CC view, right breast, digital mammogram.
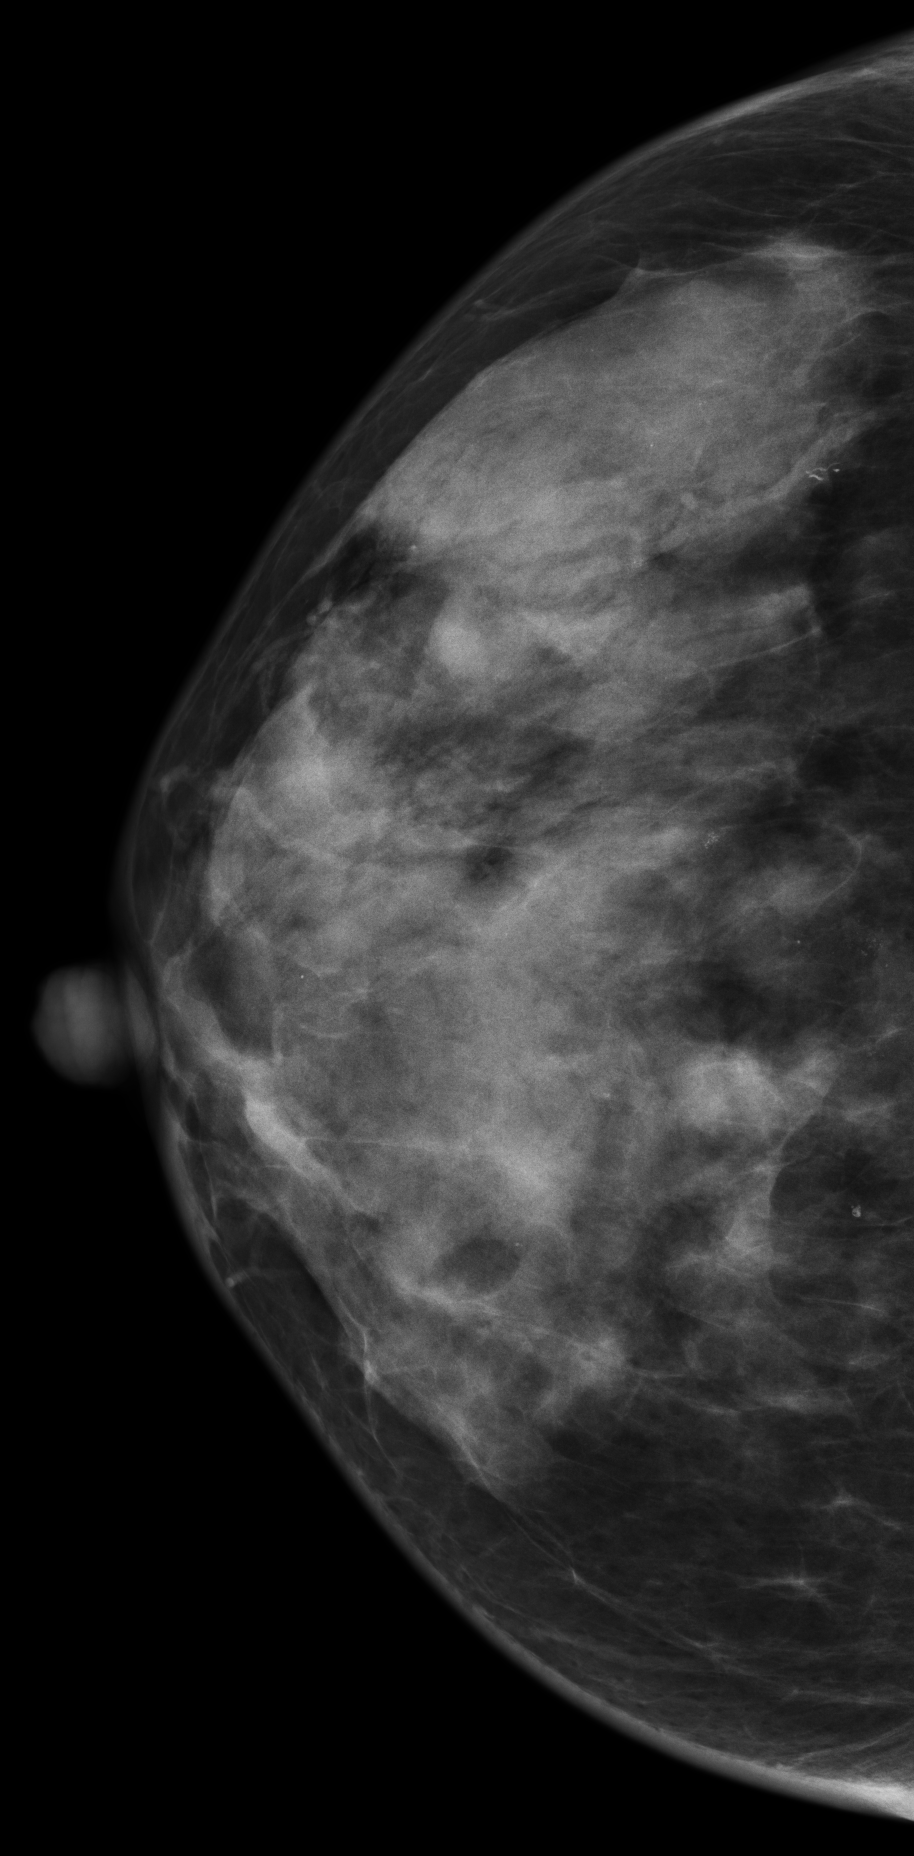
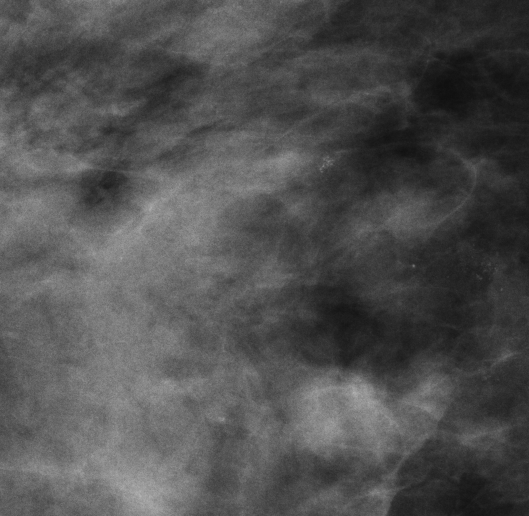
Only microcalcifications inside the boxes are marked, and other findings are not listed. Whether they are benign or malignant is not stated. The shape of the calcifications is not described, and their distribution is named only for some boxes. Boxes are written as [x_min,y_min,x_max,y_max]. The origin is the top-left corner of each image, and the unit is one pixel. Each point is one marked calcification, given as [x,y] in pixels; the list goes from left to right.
Marked microcalcifications in image 1: [670,805,902,995]
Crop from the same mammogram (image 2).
Marked microcalcifications in image 2: [285,129,517,319]
Number of individually marked calcifications in image 2: 8
Positions: [323,166]; [328,161]; [413,265]; [447,277]; [480,278]; [485,270]; [489,264]; [501,289]